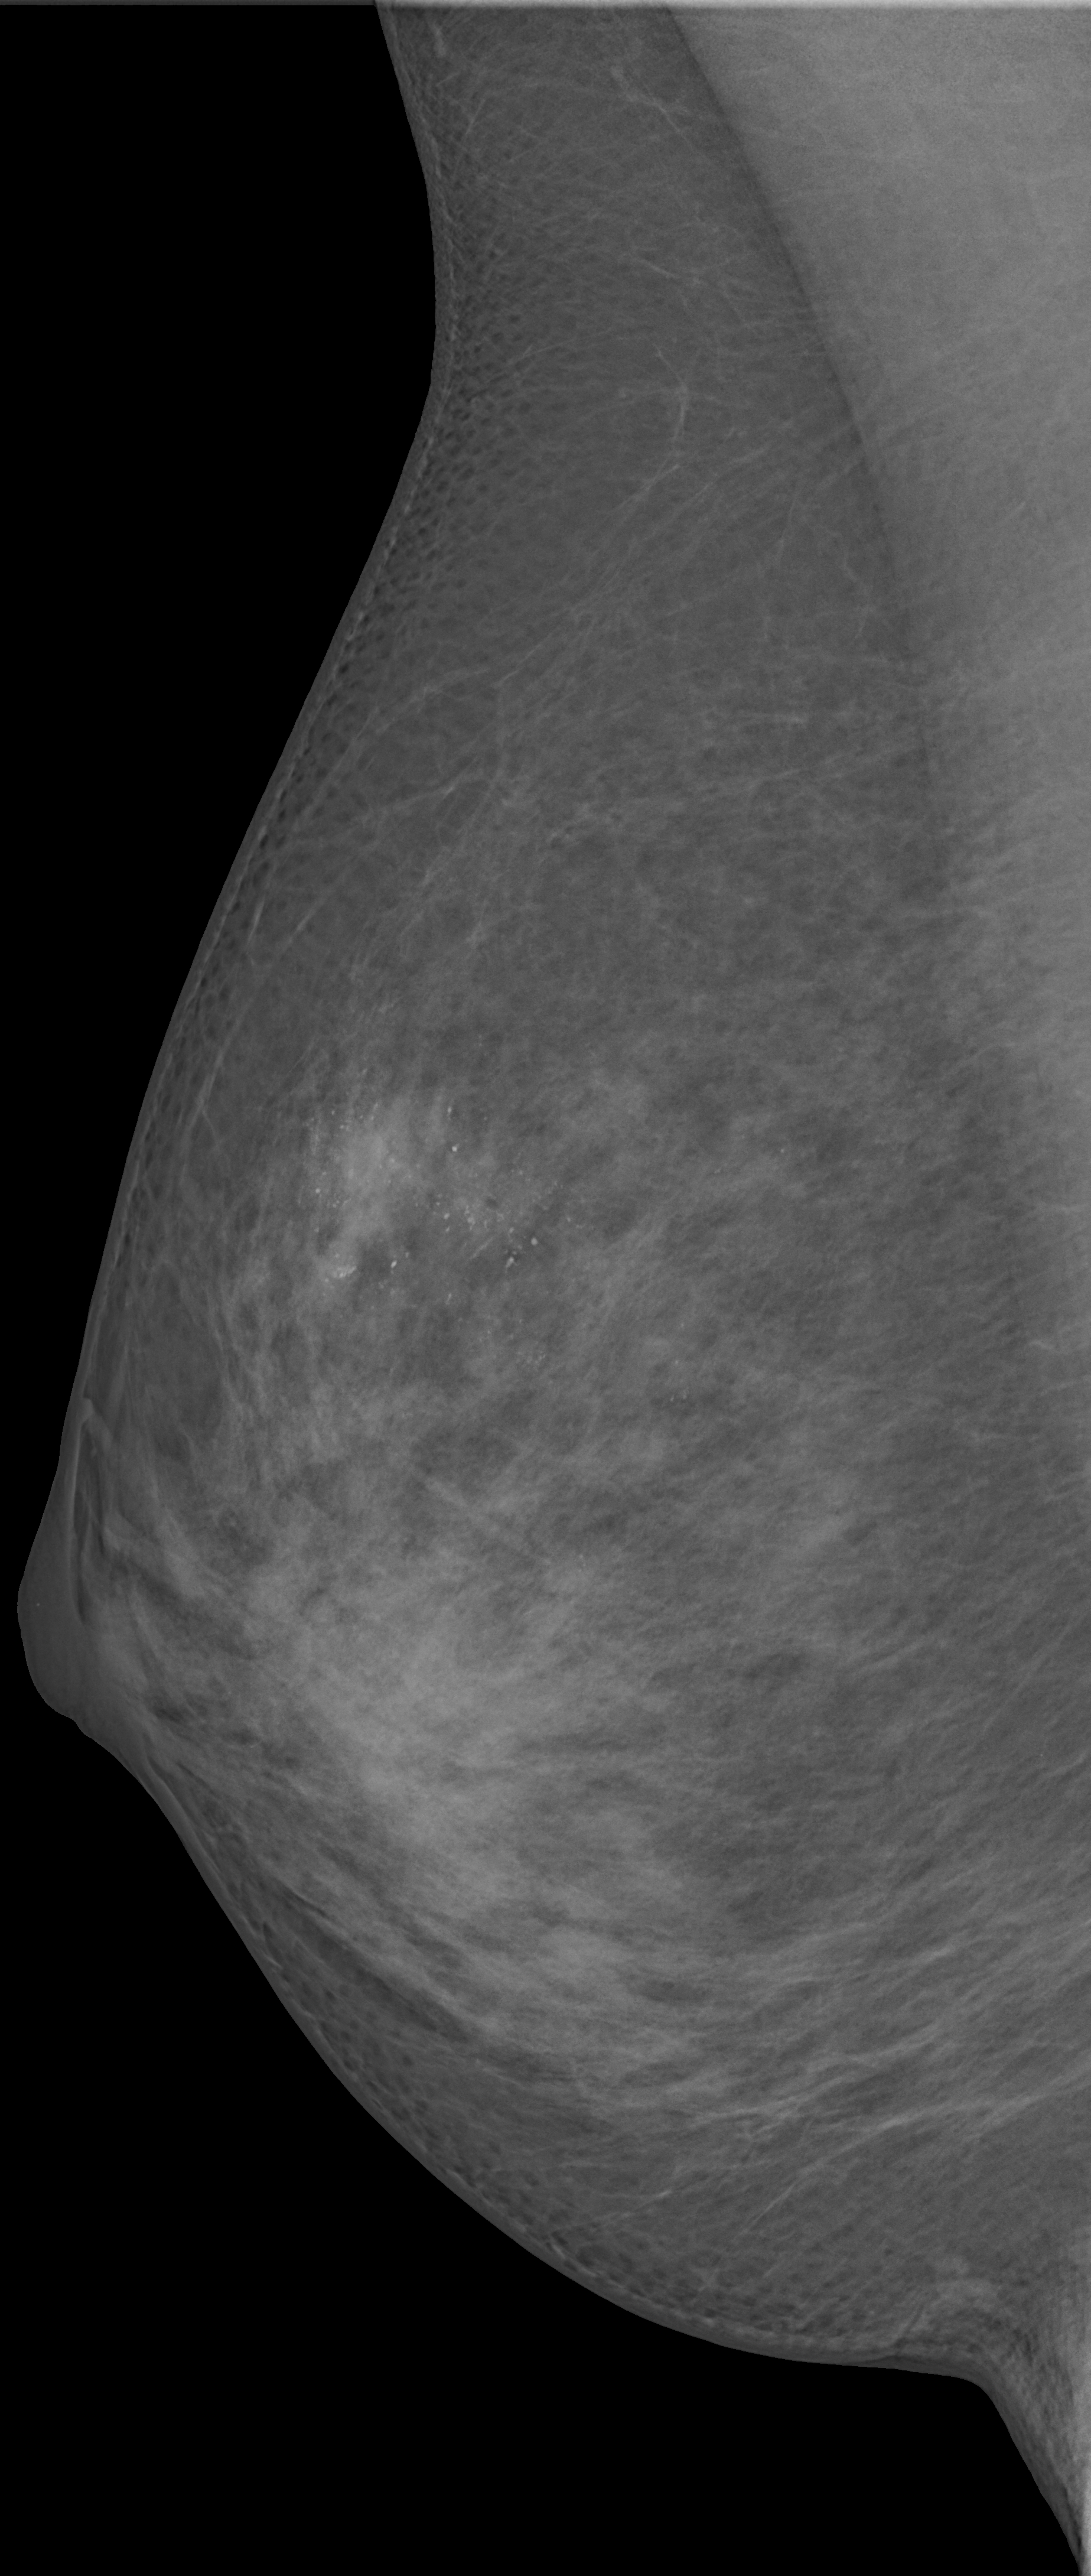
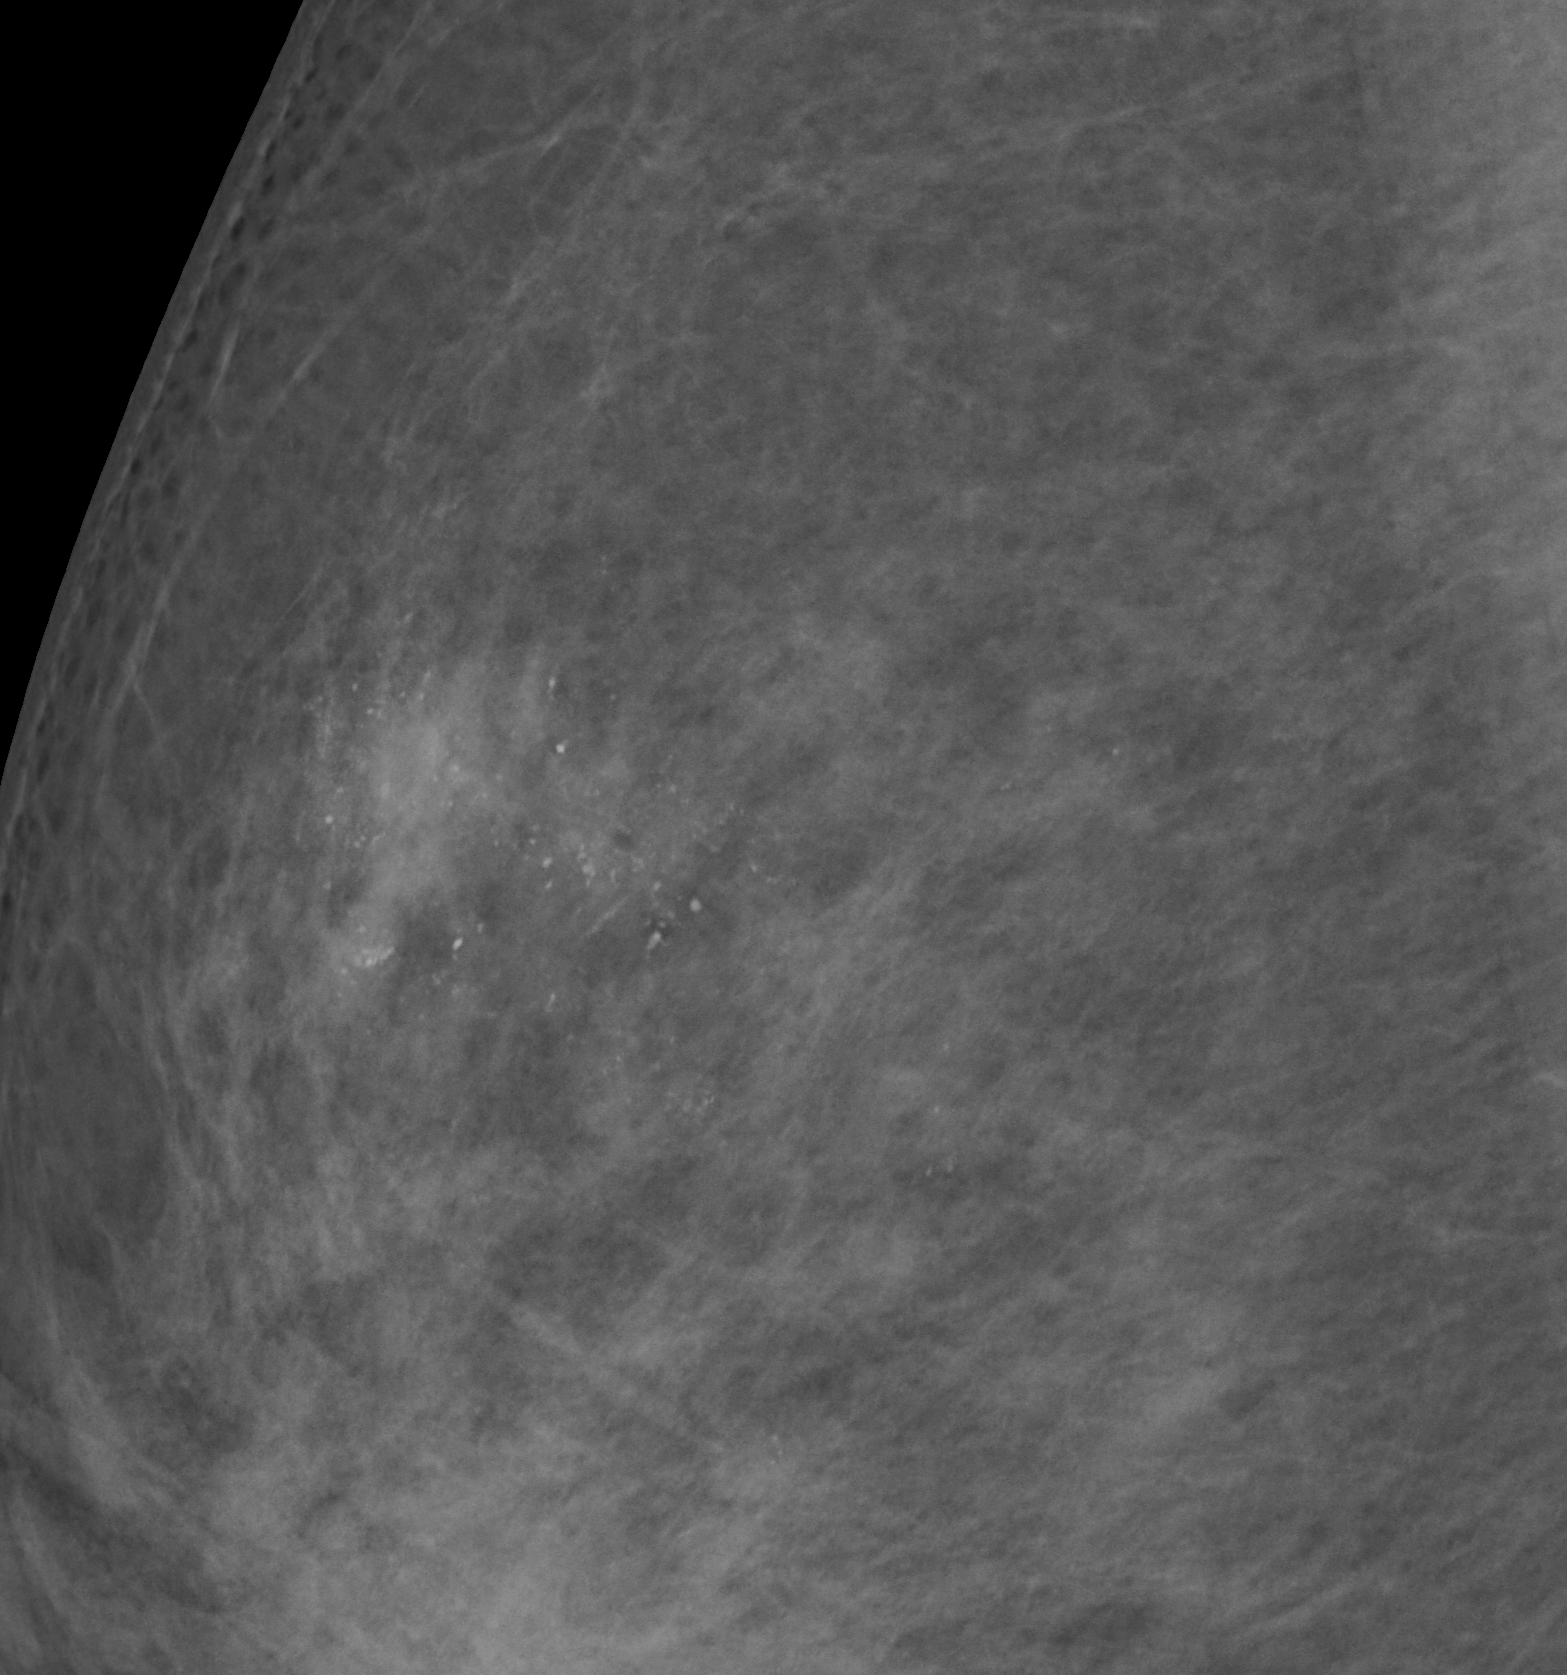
Digital mammography, right breast, MLO projection.
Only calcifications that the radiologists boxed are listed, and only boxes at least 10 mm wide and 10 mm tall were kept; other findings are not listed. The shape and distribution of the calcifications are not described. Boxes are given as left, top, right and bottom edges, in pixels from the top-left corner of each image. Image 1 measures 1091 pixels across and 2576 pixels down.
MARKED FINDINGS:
In image 1, one box marks microcalcifications, at (left=291, top=1092, right=670, bottom=1554).
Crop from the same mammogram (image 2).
The marked calcifications lie within (left=284, top=652, right=925, bottom=1435) in image 2.